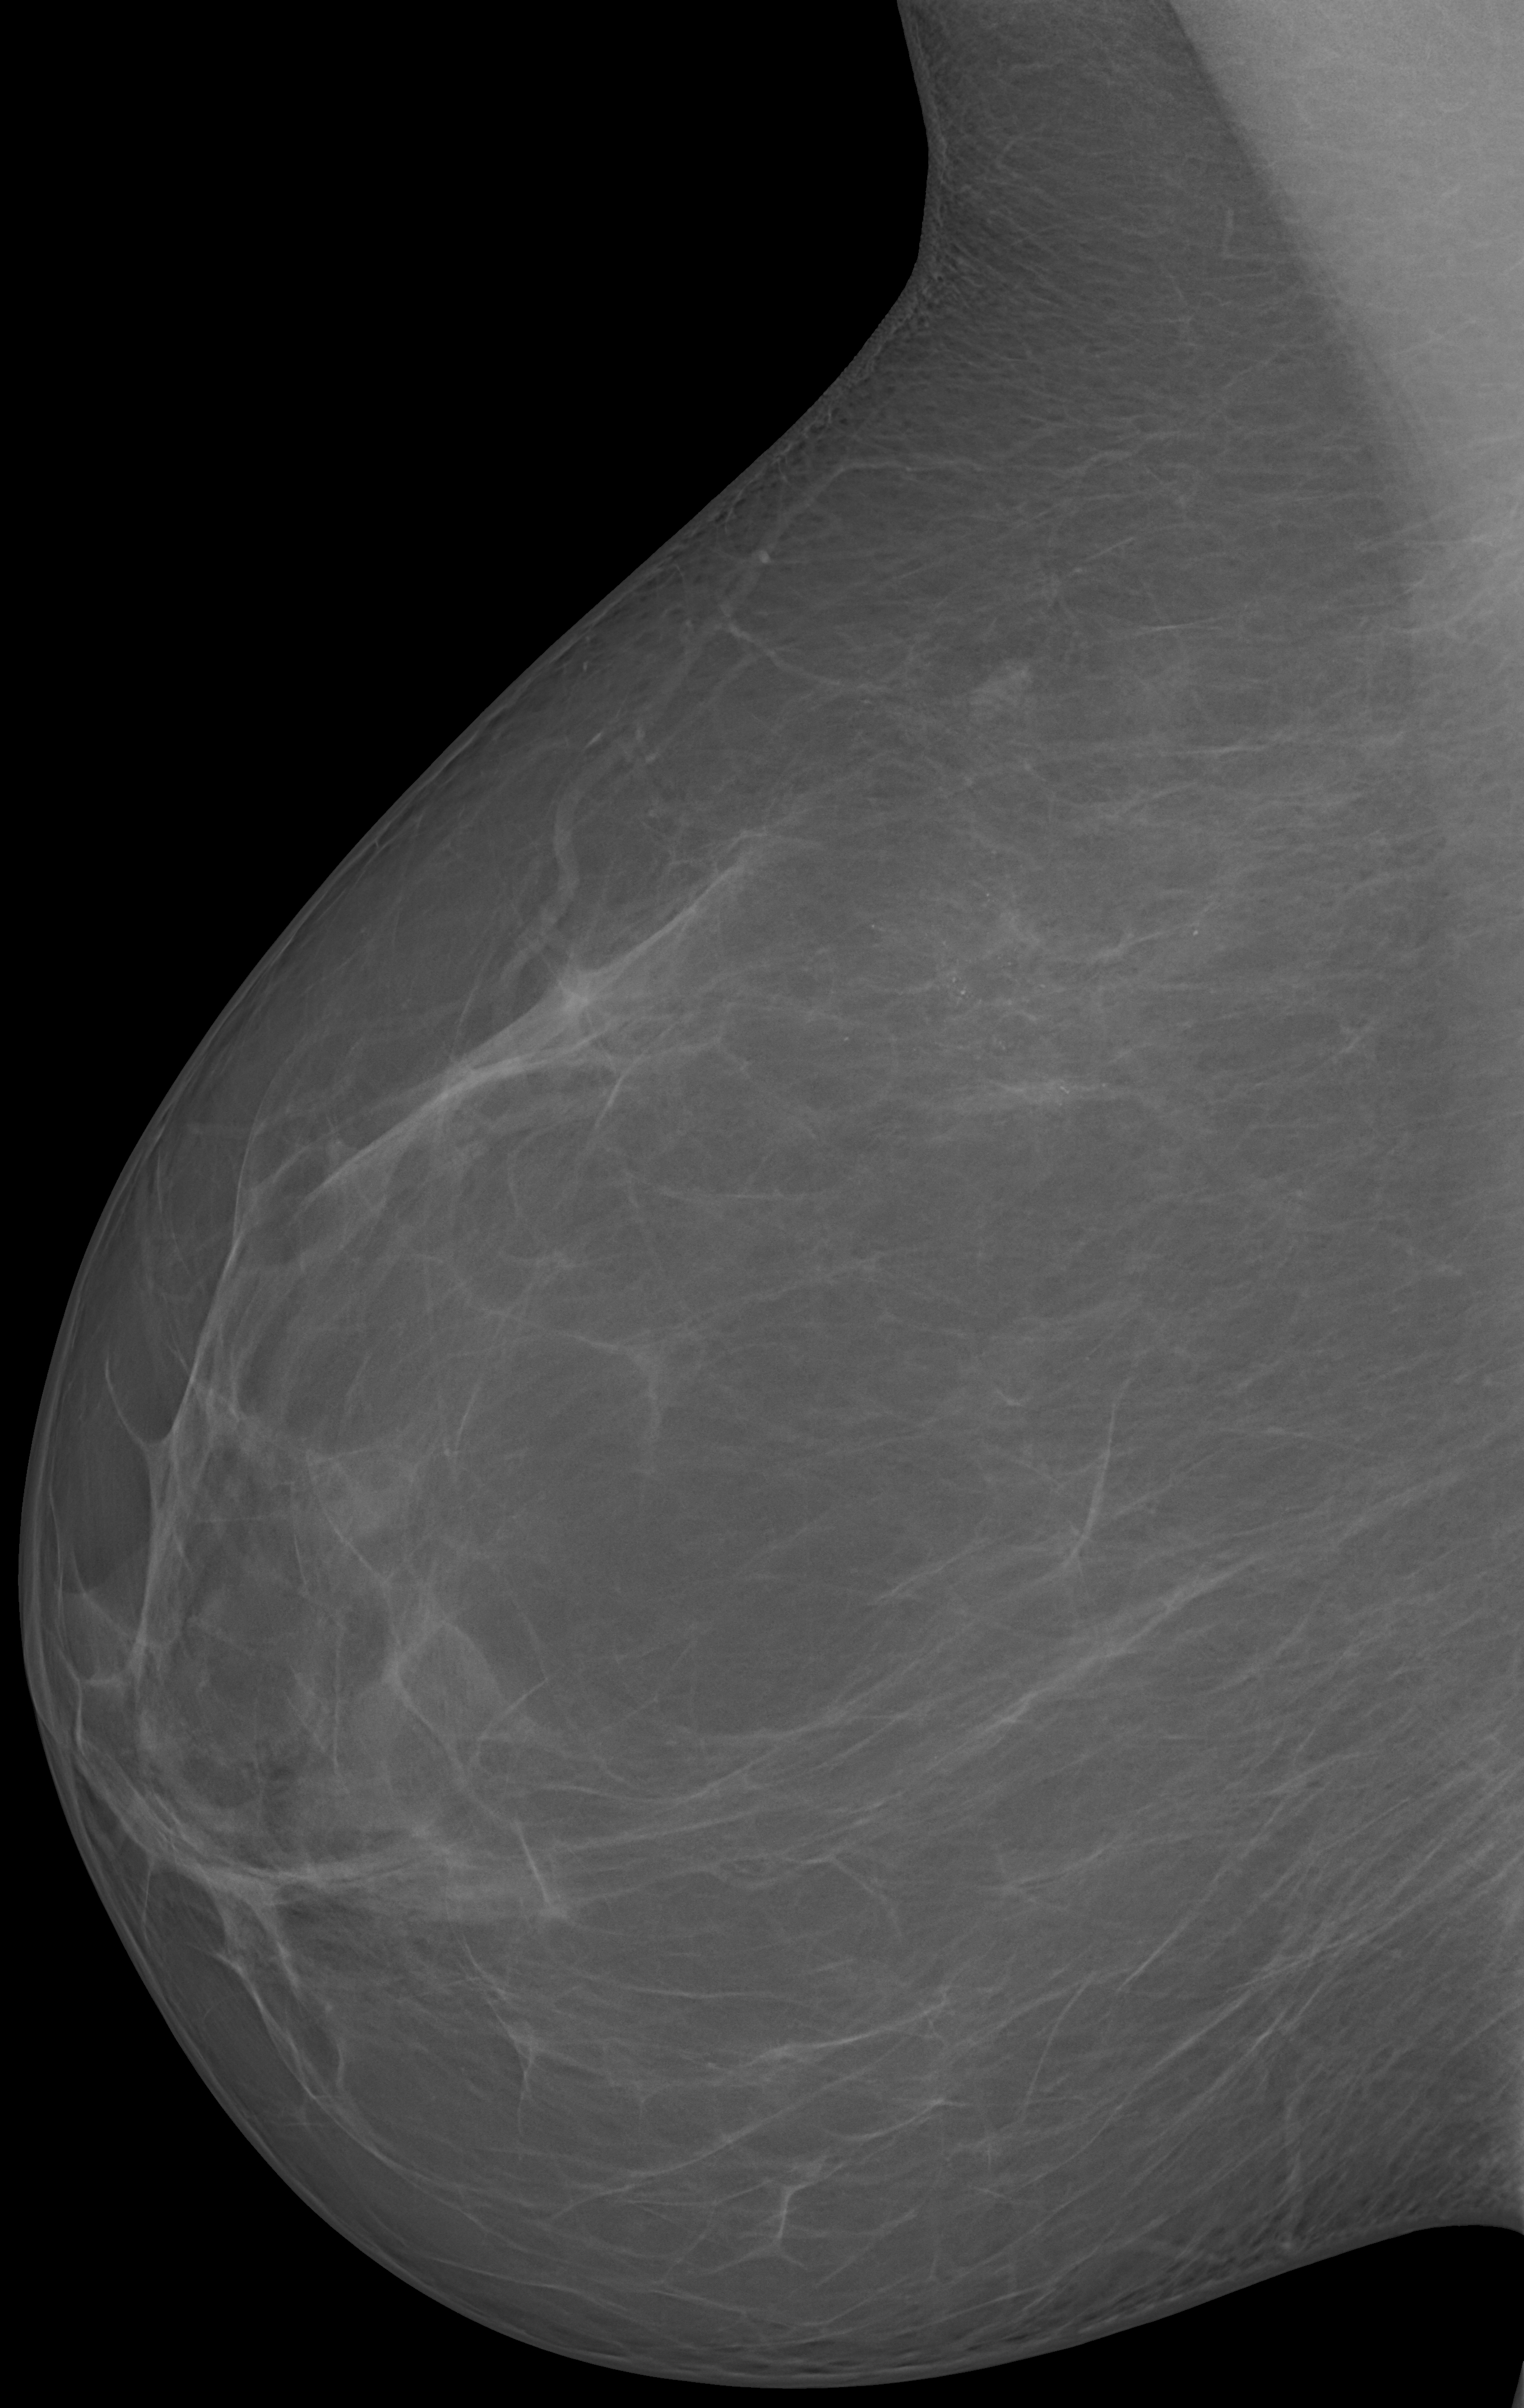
Mammogram of the right breast, mediolateral oblique view.
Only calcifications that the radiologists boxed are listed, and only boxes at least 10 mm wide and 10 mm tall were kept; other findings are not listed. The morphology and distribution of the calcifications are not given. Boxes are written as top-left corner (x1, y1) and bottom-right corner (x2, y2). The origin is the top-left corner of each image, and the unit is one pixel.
The radiologists marked microcalcifications in image 1: {"x1": 783, "y1": 860, "x2": 1267, "y2": 1184}.
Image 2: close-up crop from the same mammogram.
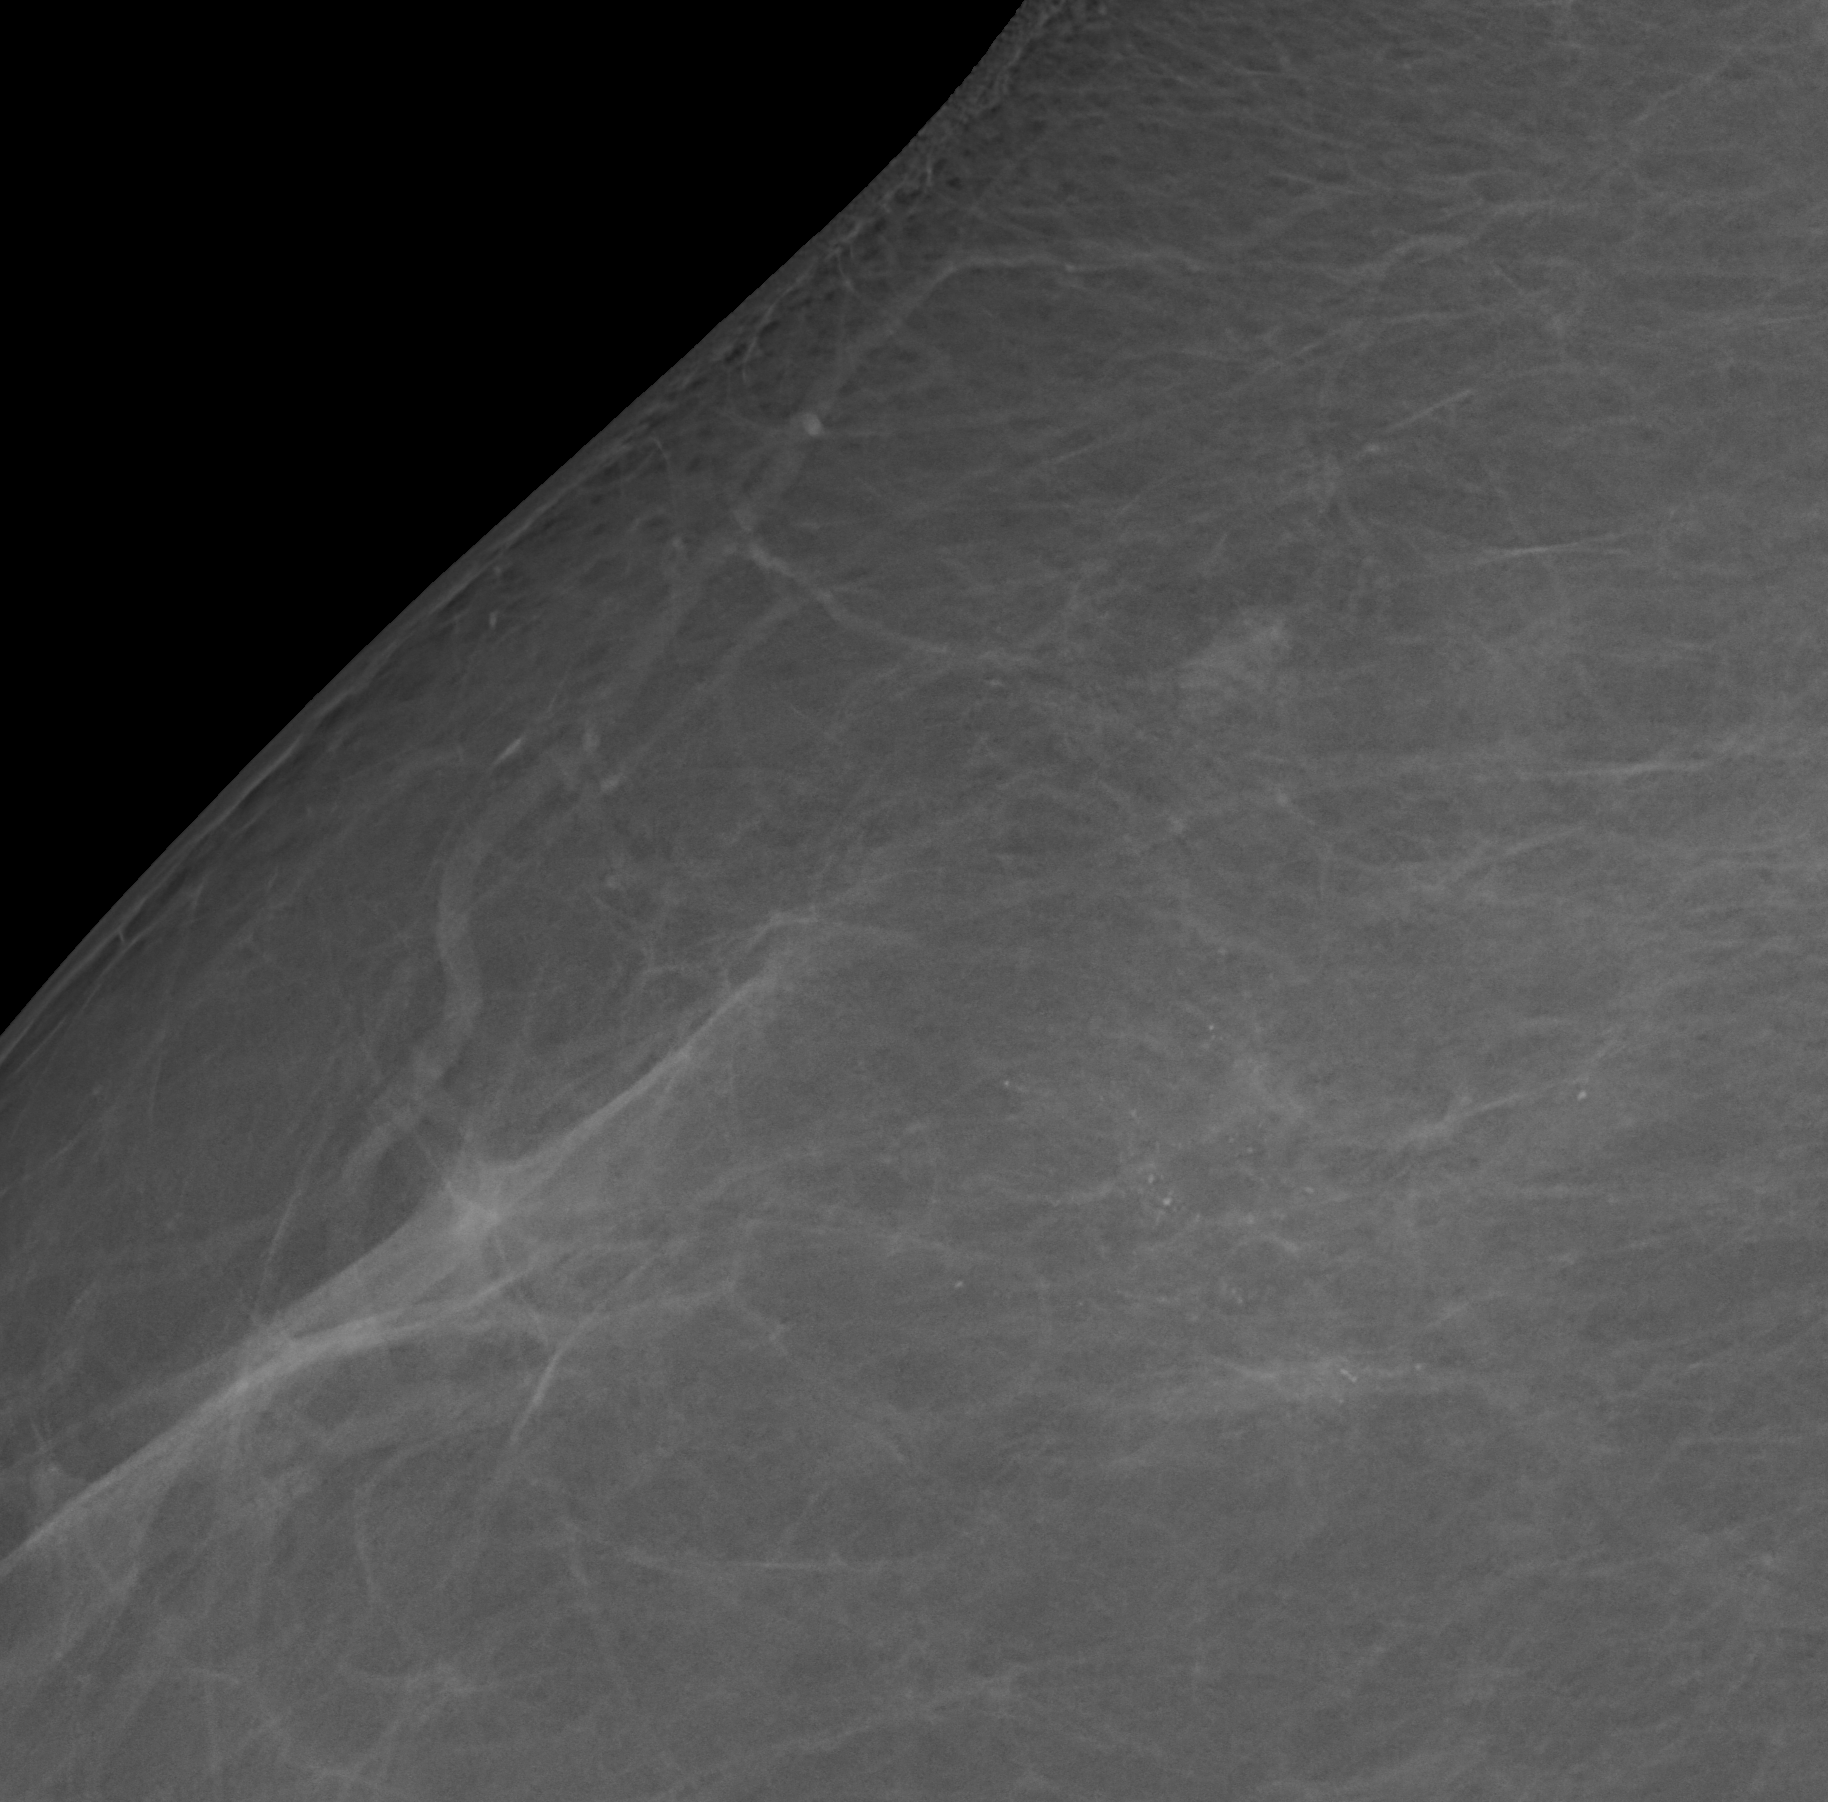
Marked in image 2: microcalcifications, at {"x1": 846, "y1": 965, "x2": 1710, "y2": 1543}.